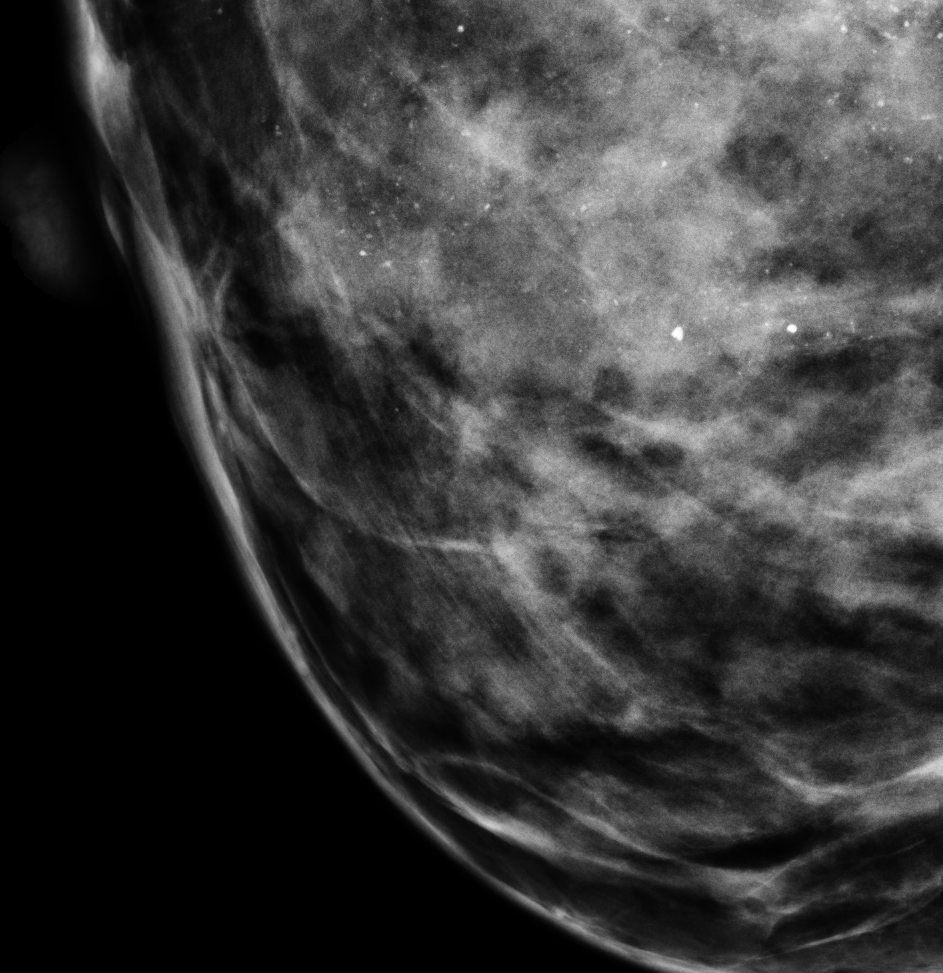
Part of a mammogram, cropped from the full view.
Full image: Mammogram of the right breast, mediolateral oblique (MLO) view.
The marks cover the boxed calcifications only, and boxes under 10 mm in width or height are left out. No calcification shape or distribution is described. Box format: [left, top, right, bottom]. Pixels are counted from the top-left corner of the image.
Calcifications are marked (one box): [347, 140, 503, 298].